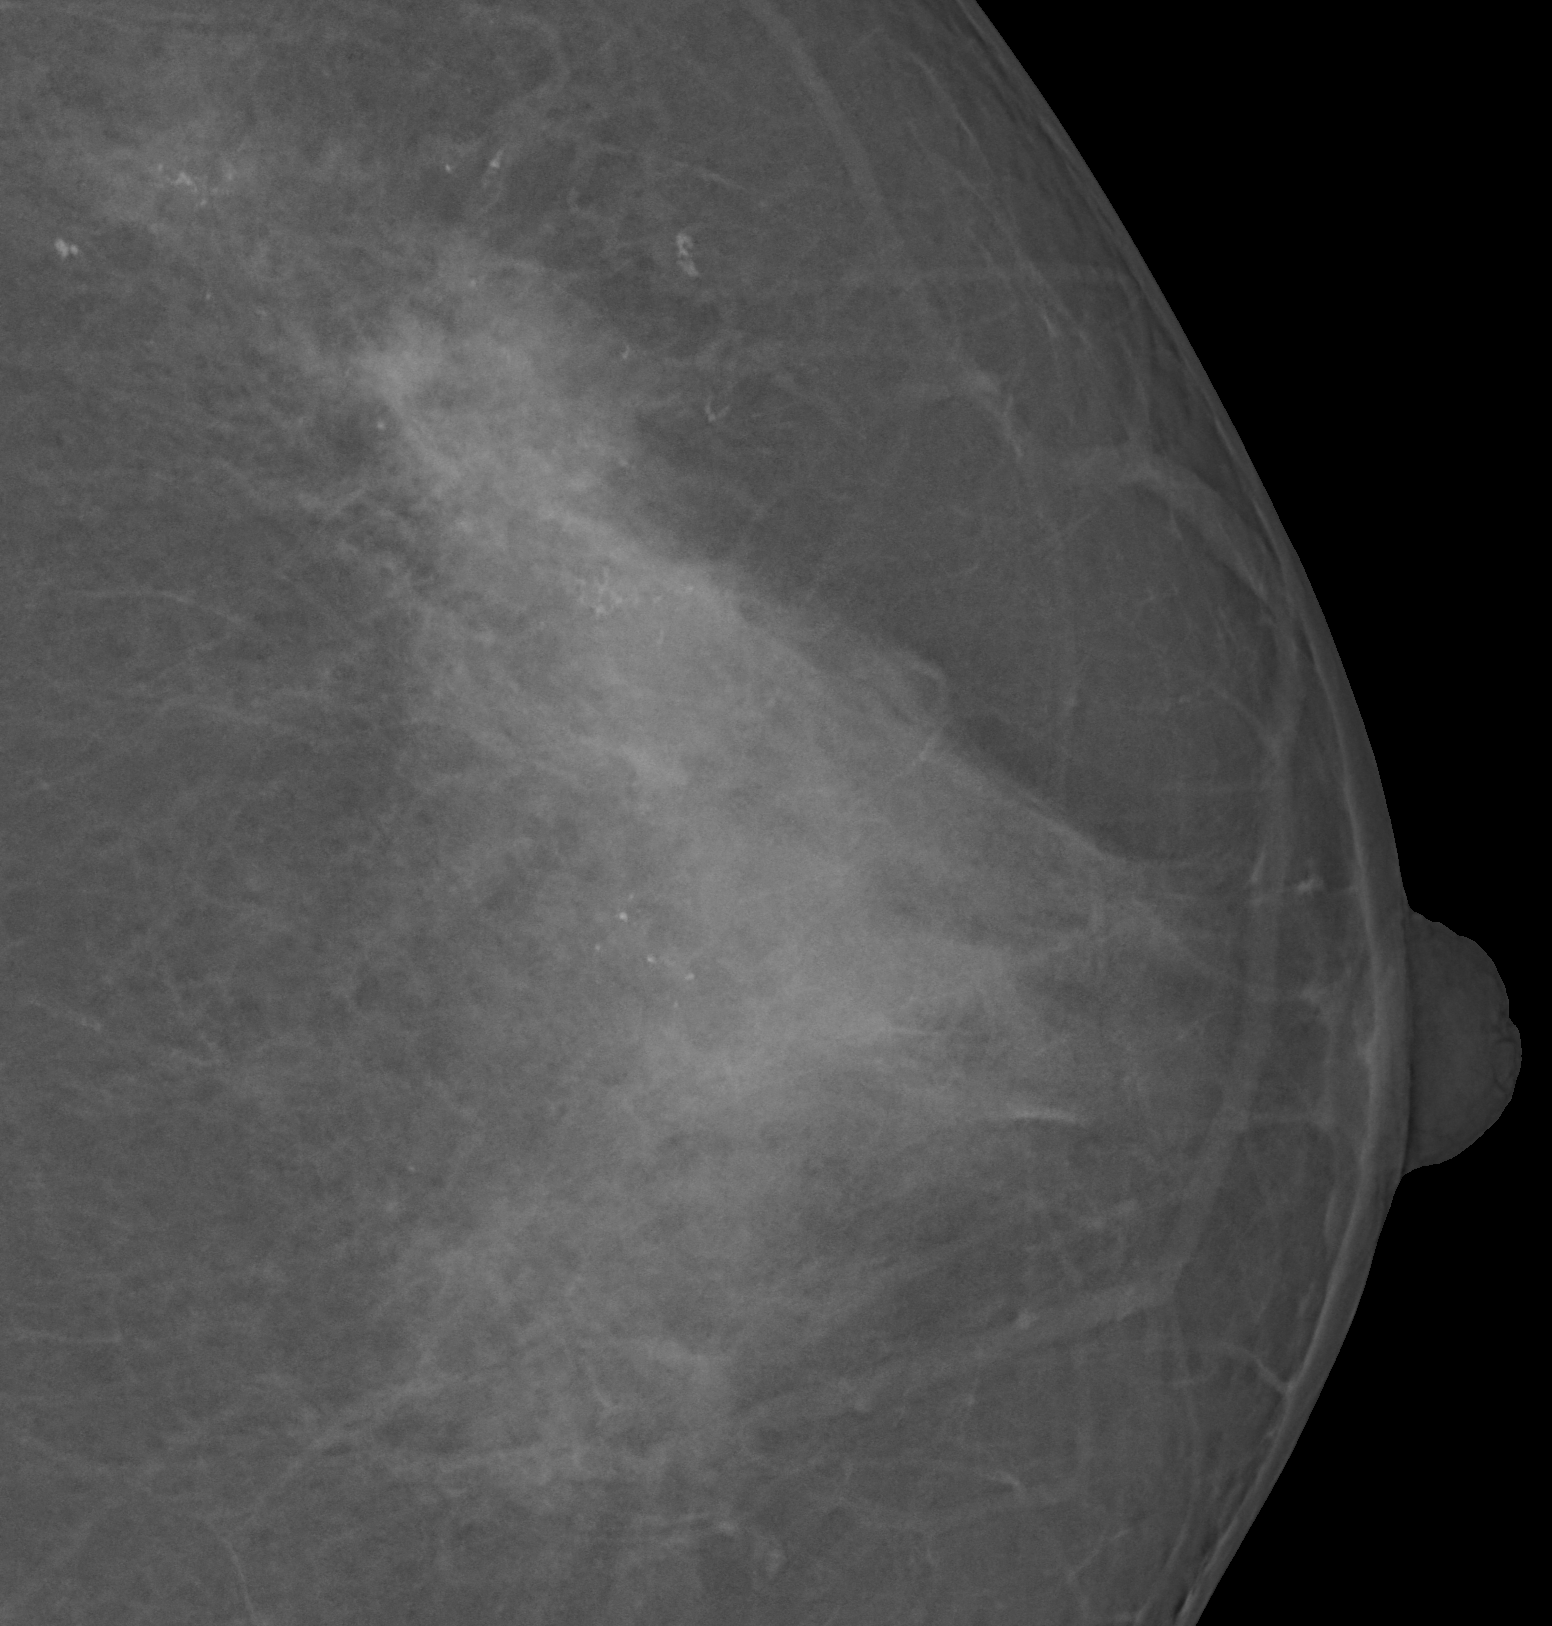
This image is cropped from a mammogram.
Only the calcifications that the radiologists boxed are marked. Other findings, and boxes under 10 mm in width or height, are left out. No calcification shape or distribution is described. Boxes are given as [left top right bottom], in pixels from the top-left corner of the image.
Microcalcifications are marked (one box): [422 501 780 1034].